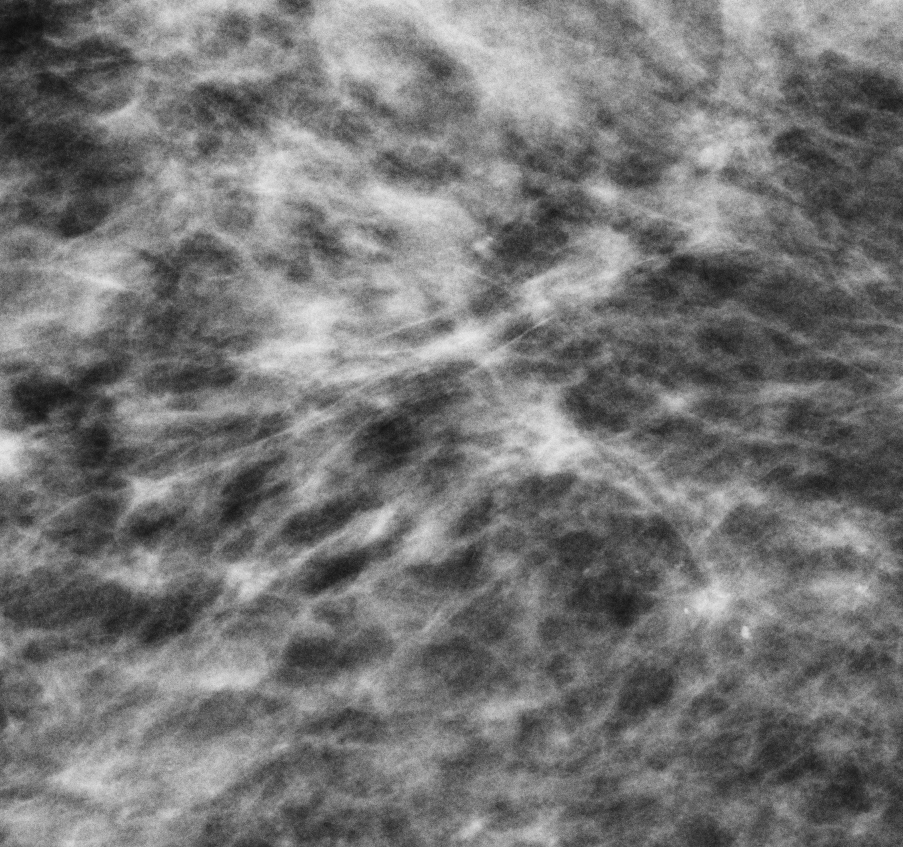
Cropped detail of a digital mammogram.
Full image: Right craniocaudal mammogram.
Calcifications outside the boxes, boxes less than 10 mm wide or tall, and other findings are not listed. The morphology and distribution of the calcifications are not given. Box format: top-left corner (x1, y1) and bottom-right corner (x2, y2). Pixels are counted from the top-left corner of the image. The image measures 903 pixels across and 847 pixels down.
Marked: microcalcifications, at {"x1": 619, "y1": 512, "x2": 824, "y2": 672}.